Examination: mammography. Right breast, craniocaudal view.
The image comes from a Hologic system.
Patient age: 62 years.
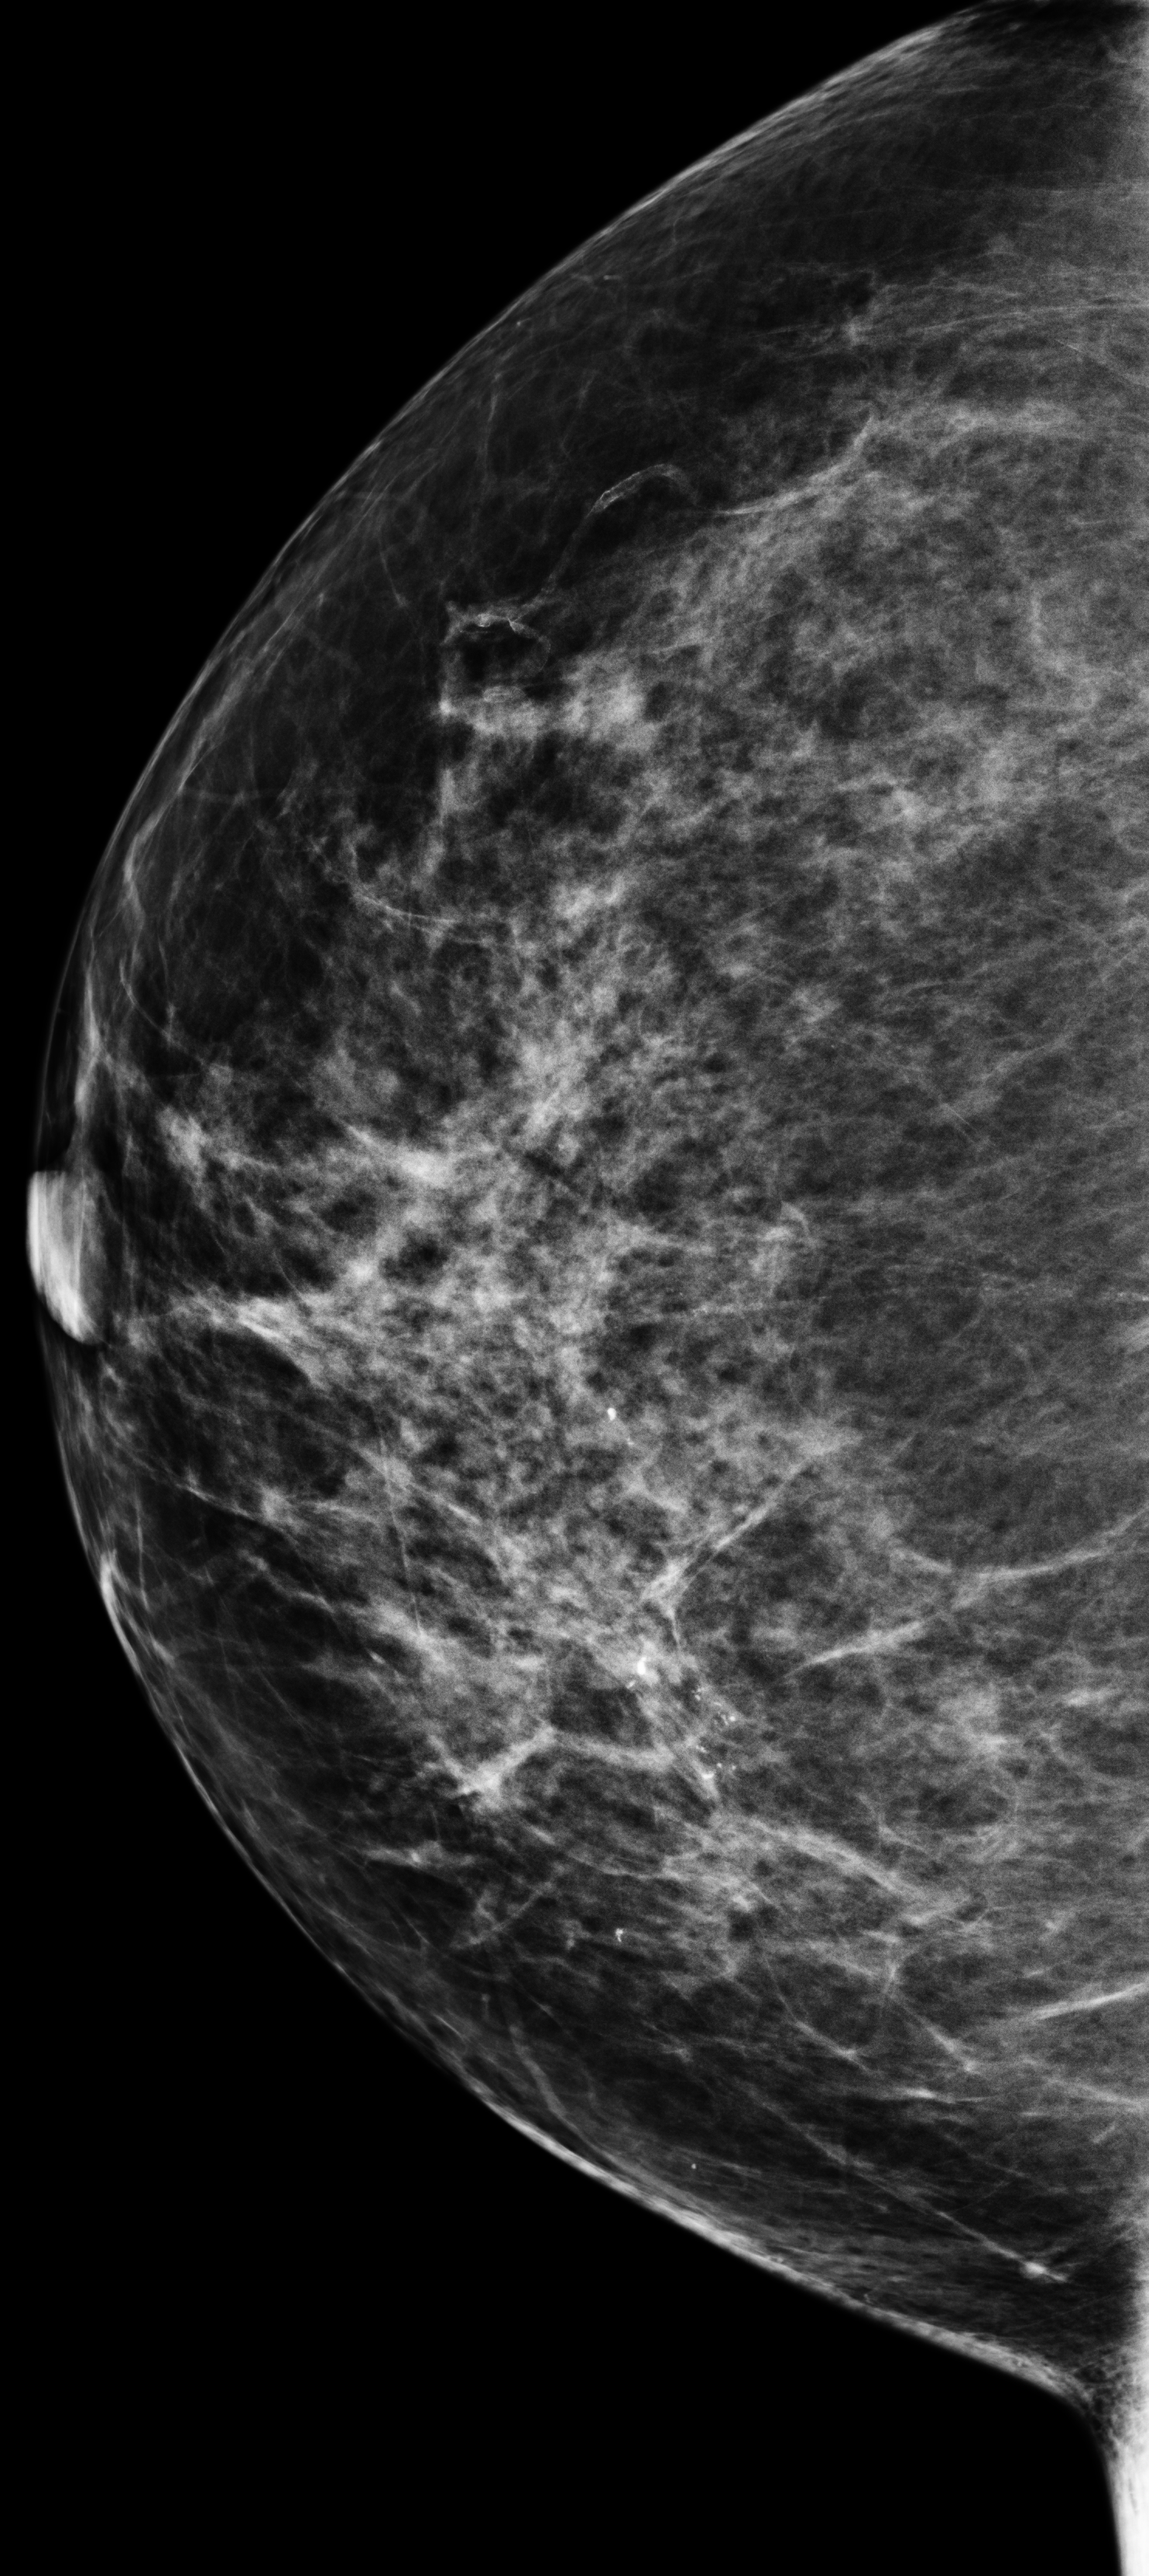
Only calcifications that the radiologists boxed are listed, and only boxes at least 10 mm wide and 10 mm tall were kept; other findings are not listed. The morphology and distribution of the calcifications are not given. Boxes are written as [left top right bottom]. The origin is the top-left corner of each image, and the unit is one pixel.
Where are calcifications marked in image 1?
In image 1, one box marks calcifications, at [627 1640 764 1821].
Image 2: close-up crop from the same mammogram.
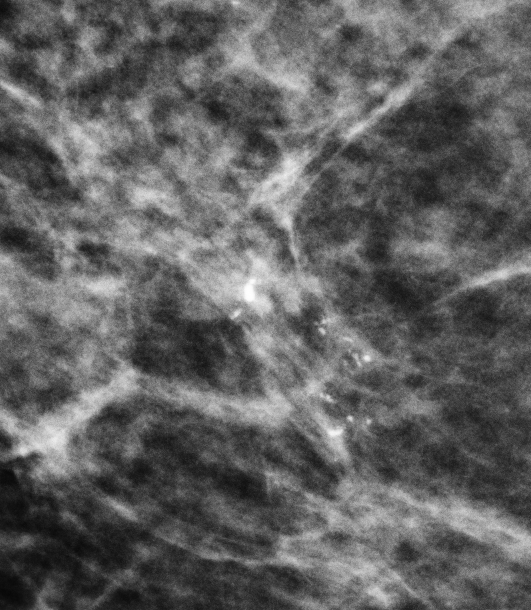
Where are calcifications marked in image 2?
The marked calcifications lie within [231 257 408 491] in image 2.